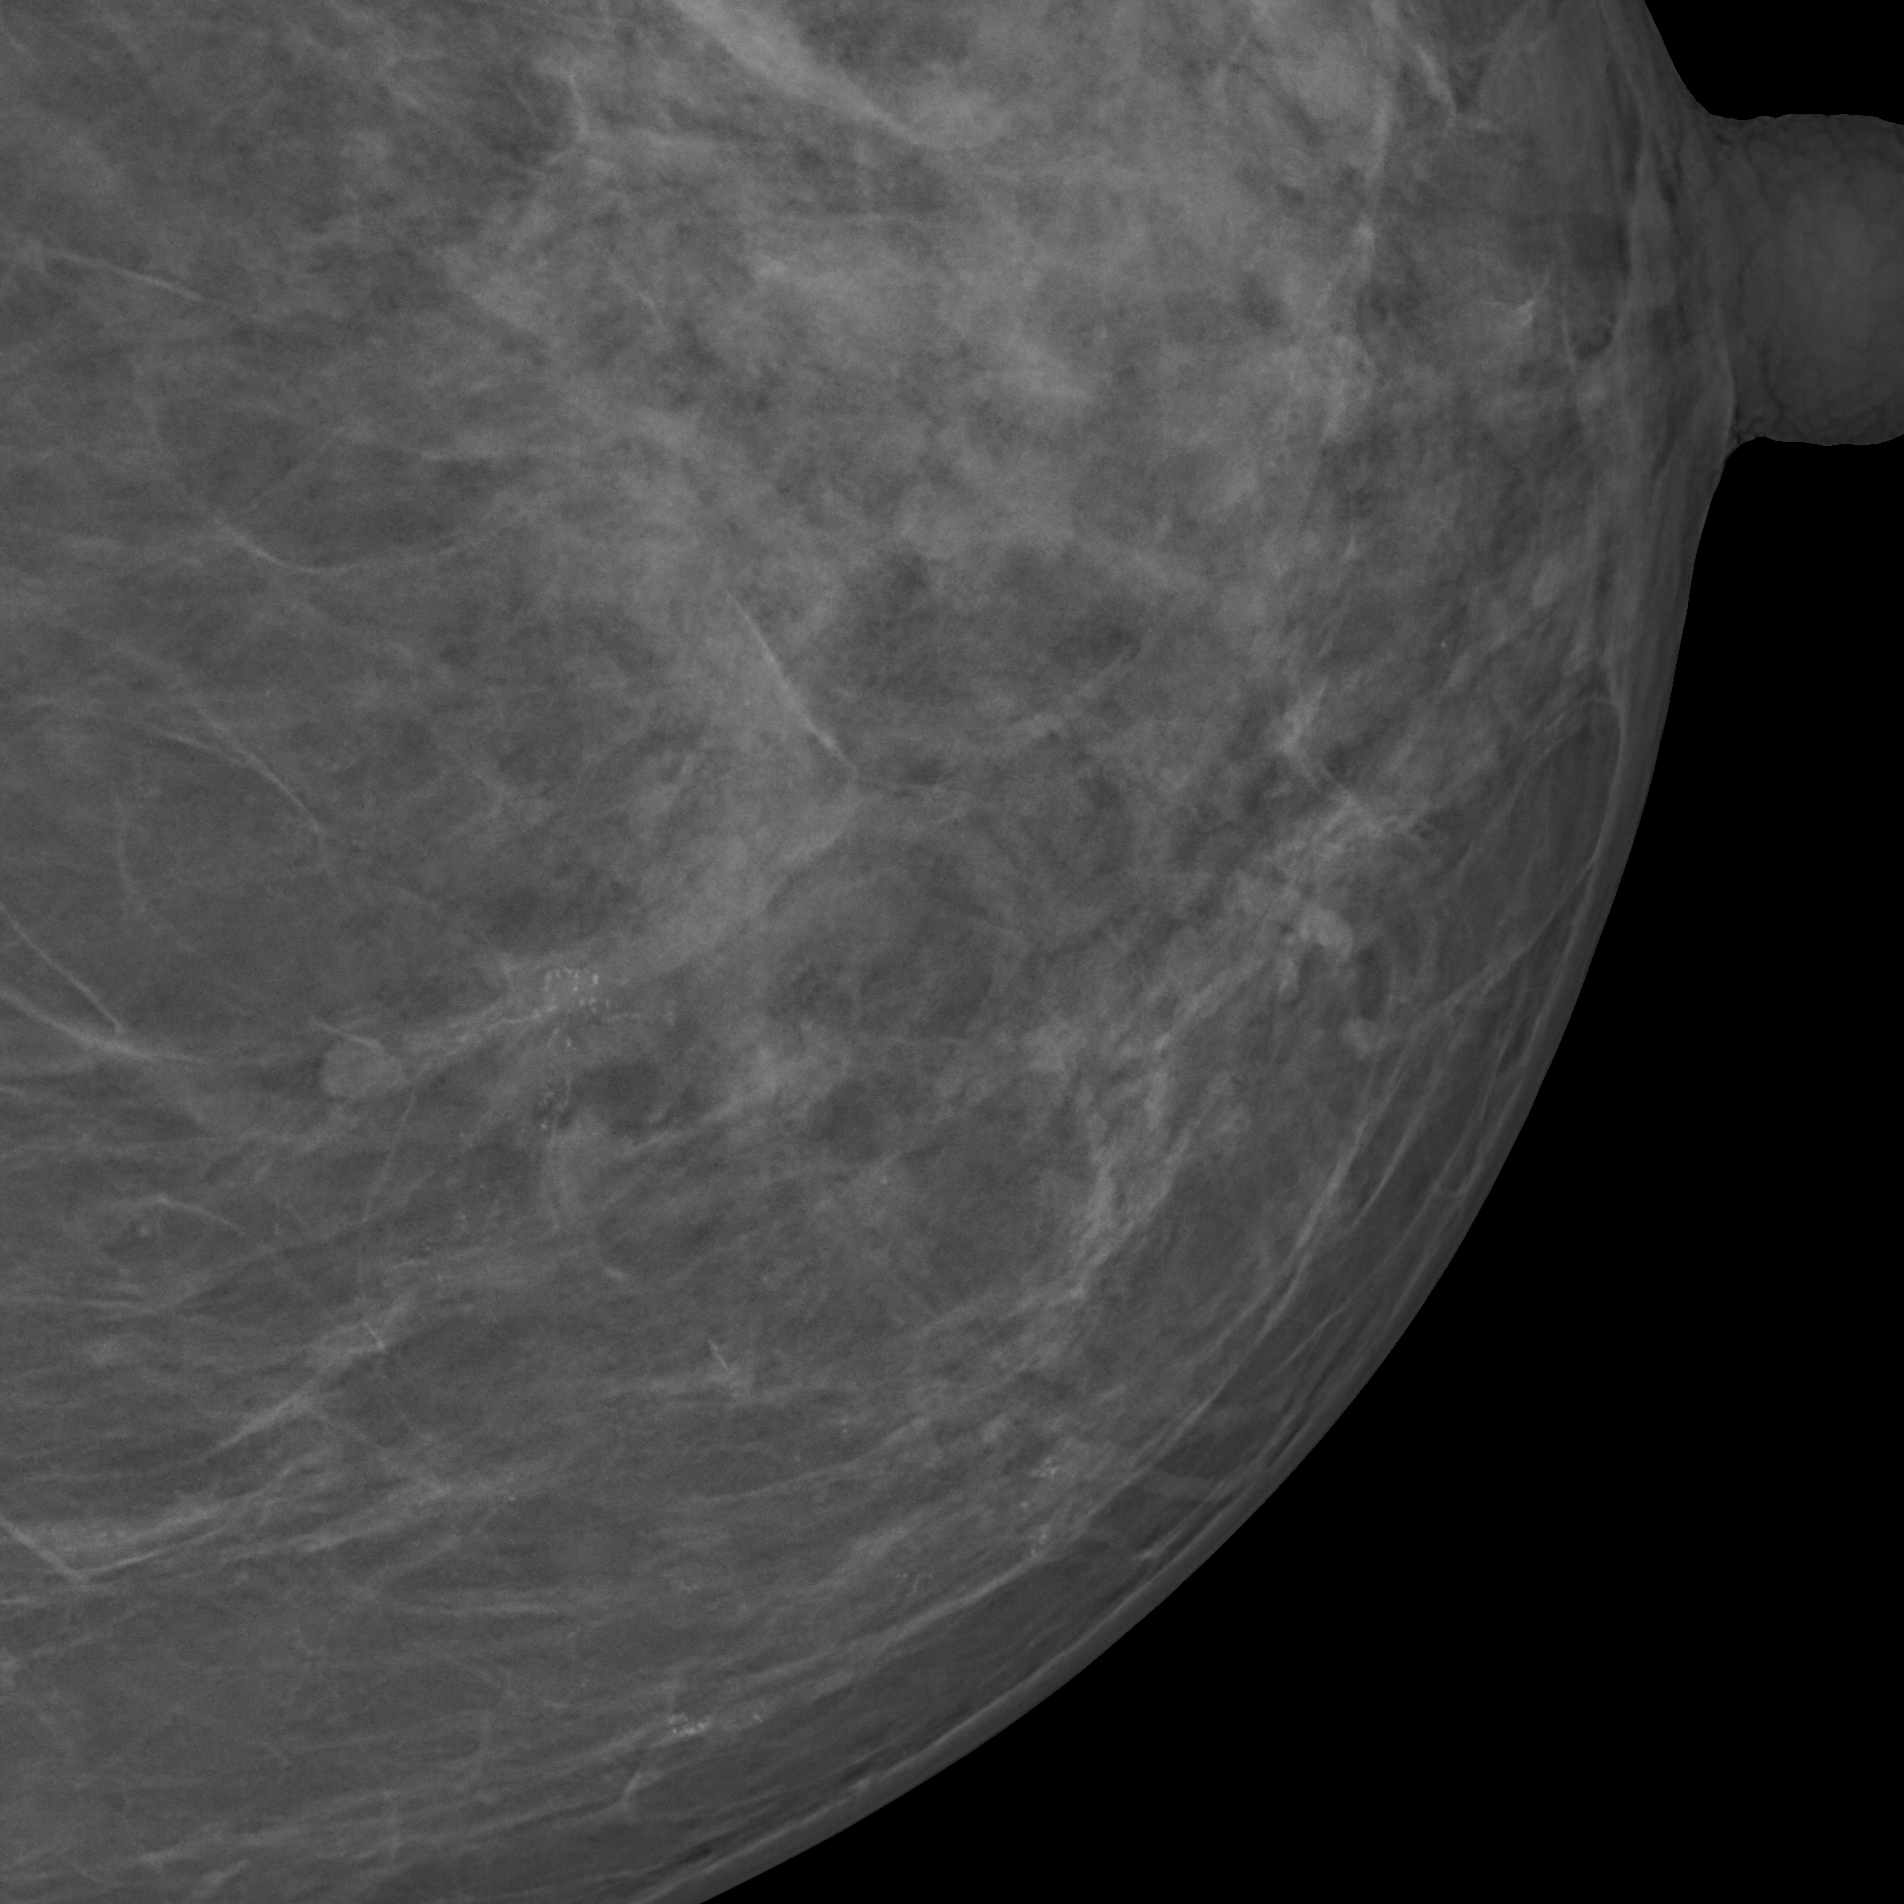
This image is cropped from a mammogram.
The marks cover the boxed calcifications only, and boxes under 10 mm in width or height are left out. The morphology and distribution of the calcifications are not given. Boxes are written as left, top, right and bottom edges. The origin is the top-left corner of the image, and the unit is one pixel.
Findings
The radiologists marked calcifications: (left=234, top=926, right=1098, bottom=1780).